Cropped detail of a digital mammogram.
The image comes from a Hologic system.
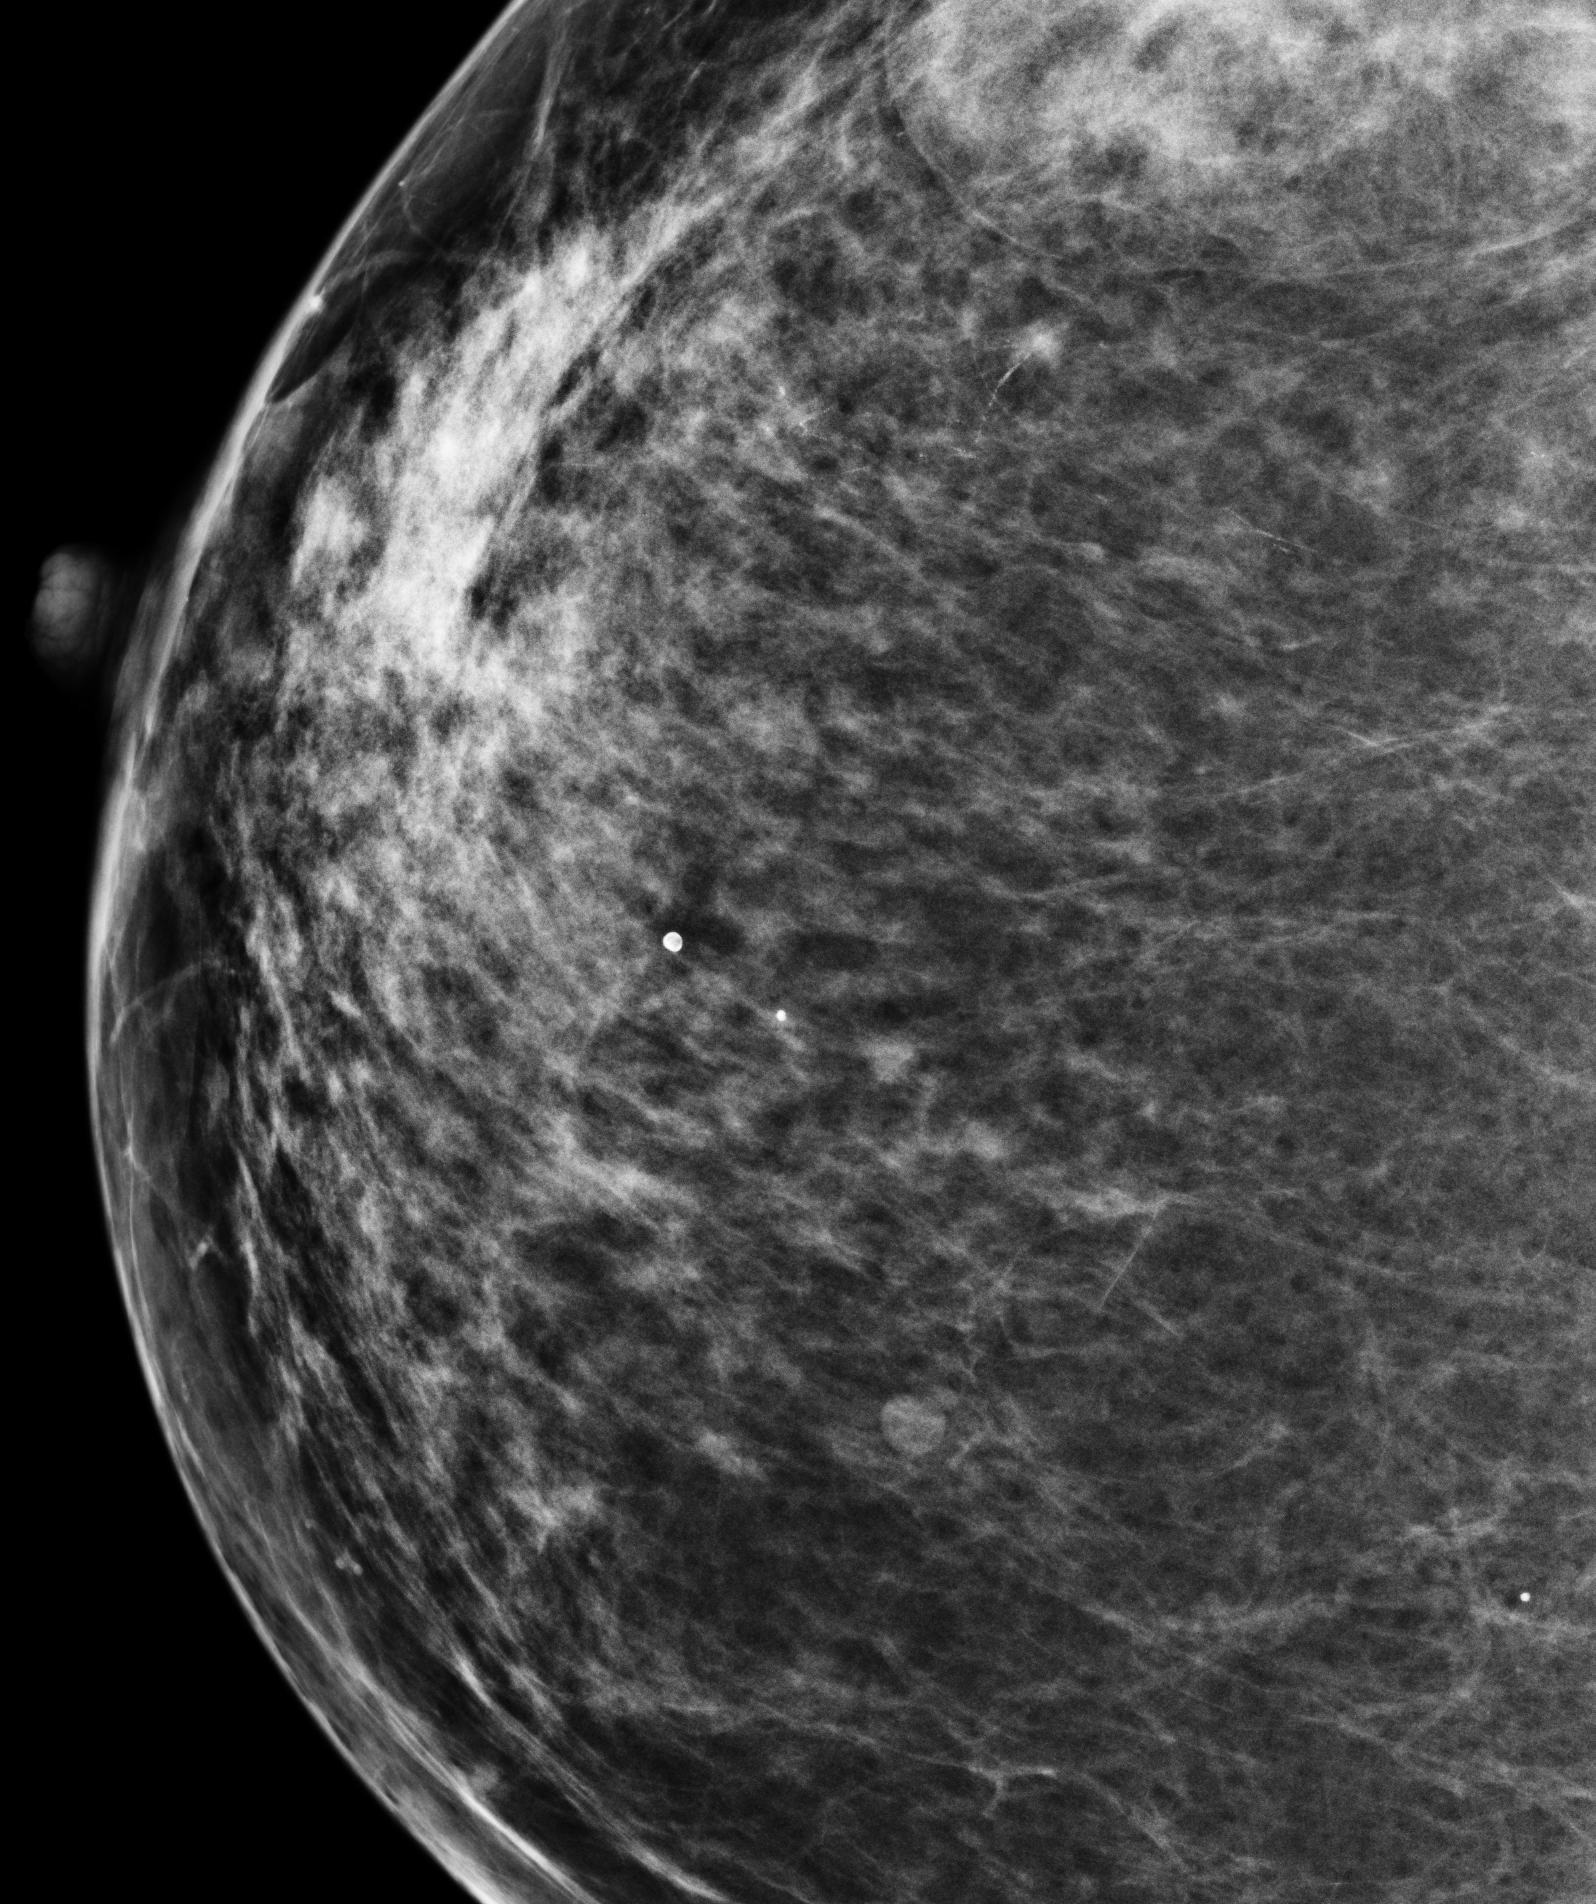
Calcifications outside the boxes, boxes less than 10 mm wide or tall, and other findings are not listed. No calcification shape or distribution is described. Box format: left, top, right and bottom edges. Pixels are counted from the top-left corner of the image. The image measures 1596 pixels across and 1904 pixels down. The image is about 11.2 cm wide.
Microcalcifications are marked (one box): {"left": 737, "top": 266, "right": 1376, "bottom": 604}.
The box measures about 45 x 24 mm (width x height).